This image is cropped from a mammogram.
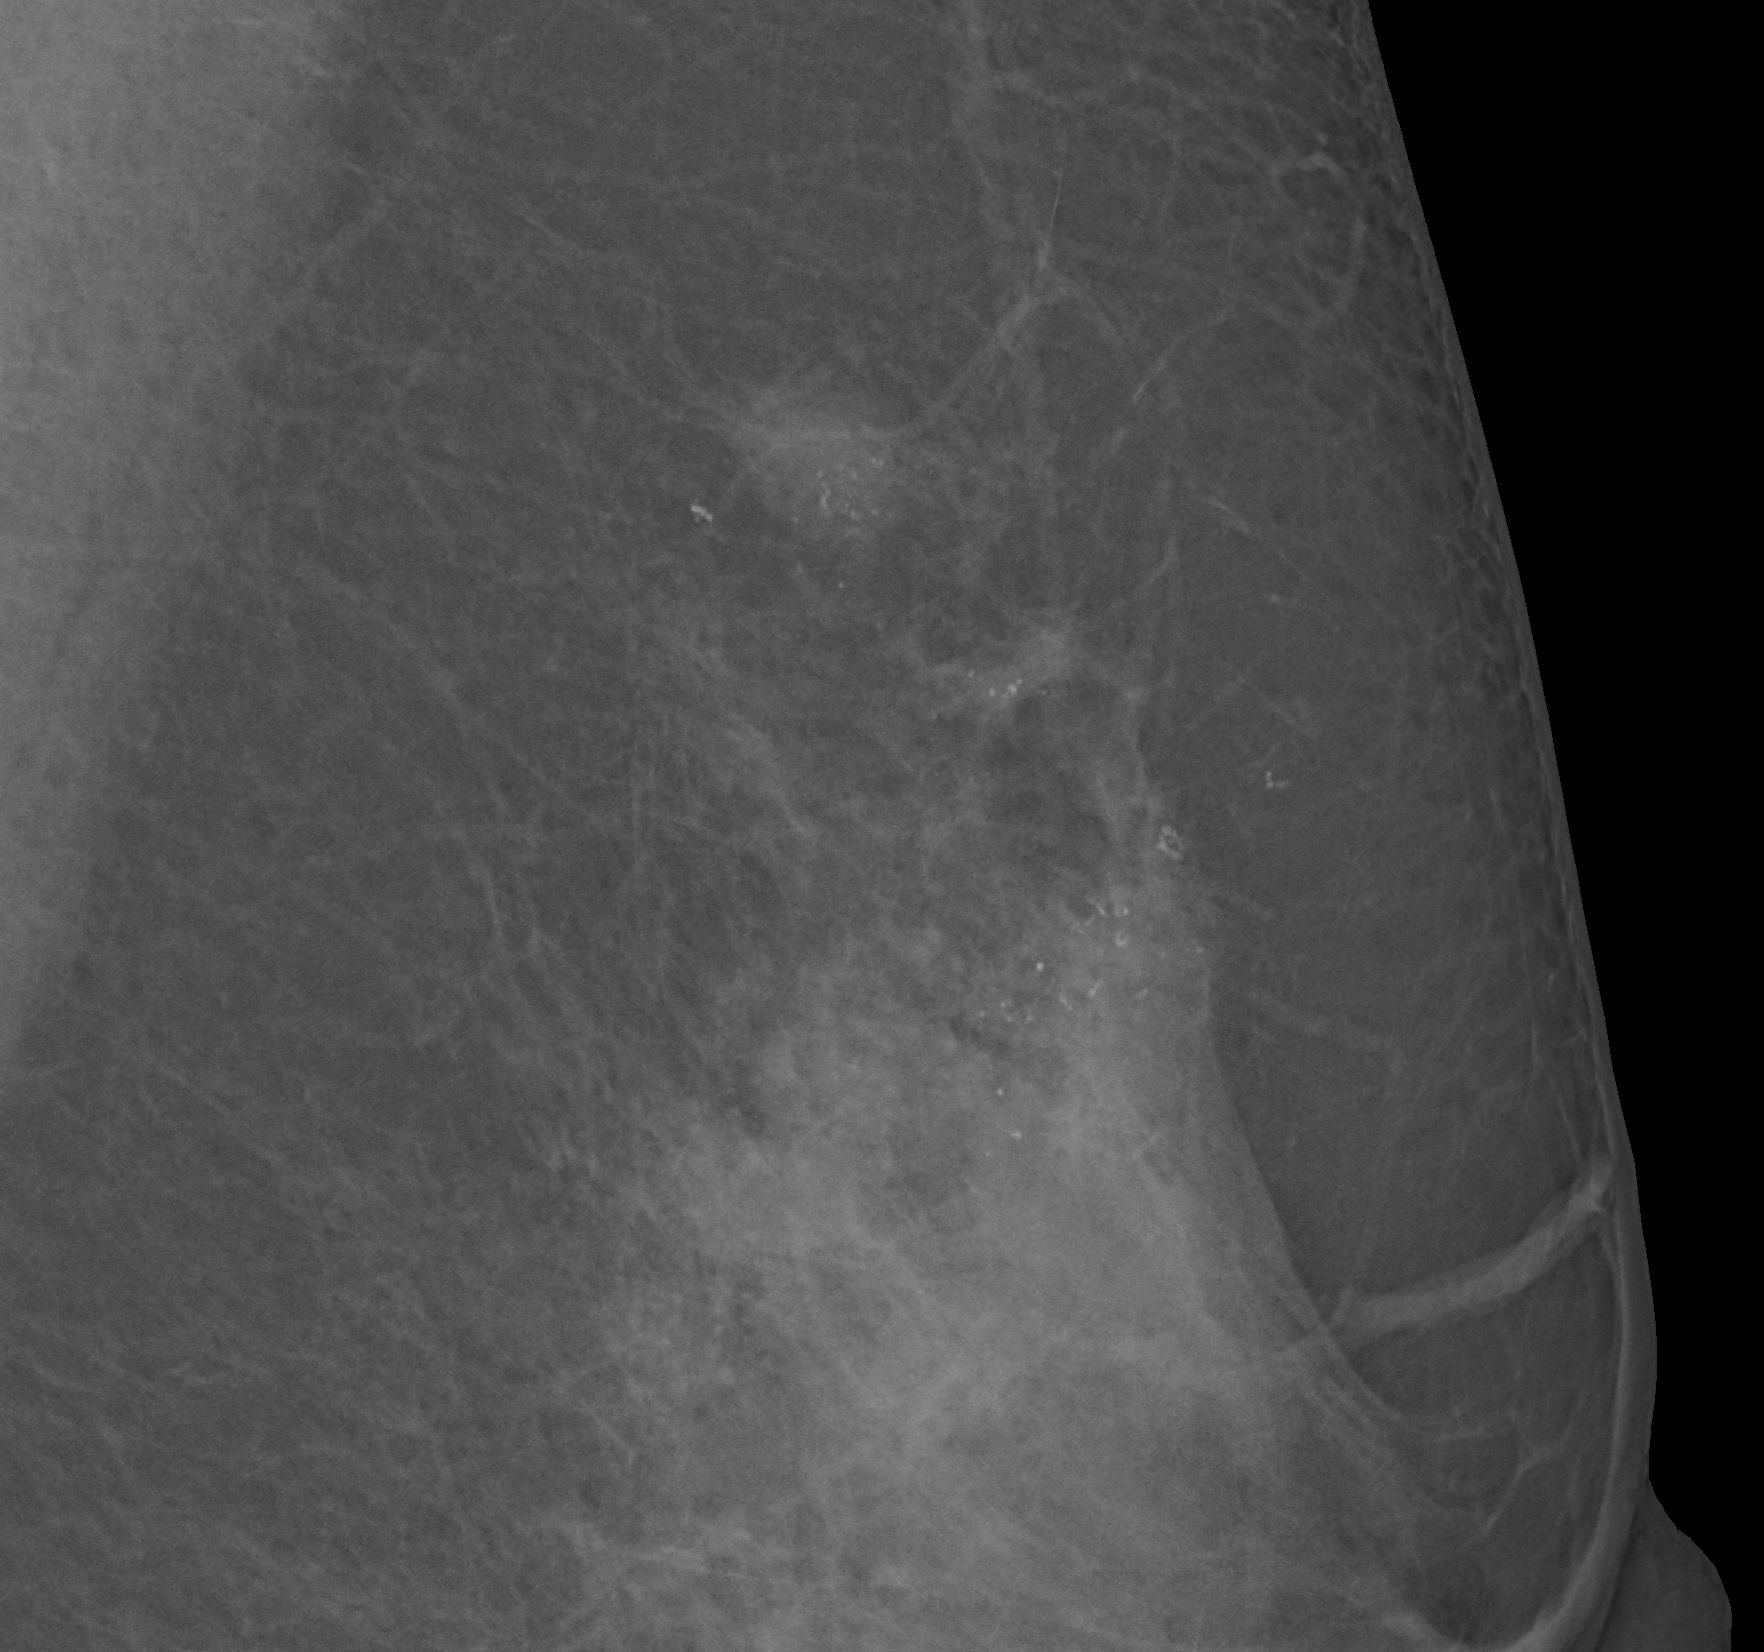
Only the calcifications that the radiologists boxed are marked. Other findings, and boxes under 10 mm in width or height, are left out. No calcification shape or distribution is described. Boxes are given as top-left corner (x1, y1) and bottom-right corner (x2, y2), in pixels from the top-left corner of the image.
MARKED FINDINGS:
In the image, one box marks calcifications, at {"x1": 914, "y1": 613, "x2": 1212, "y2": 1190}.